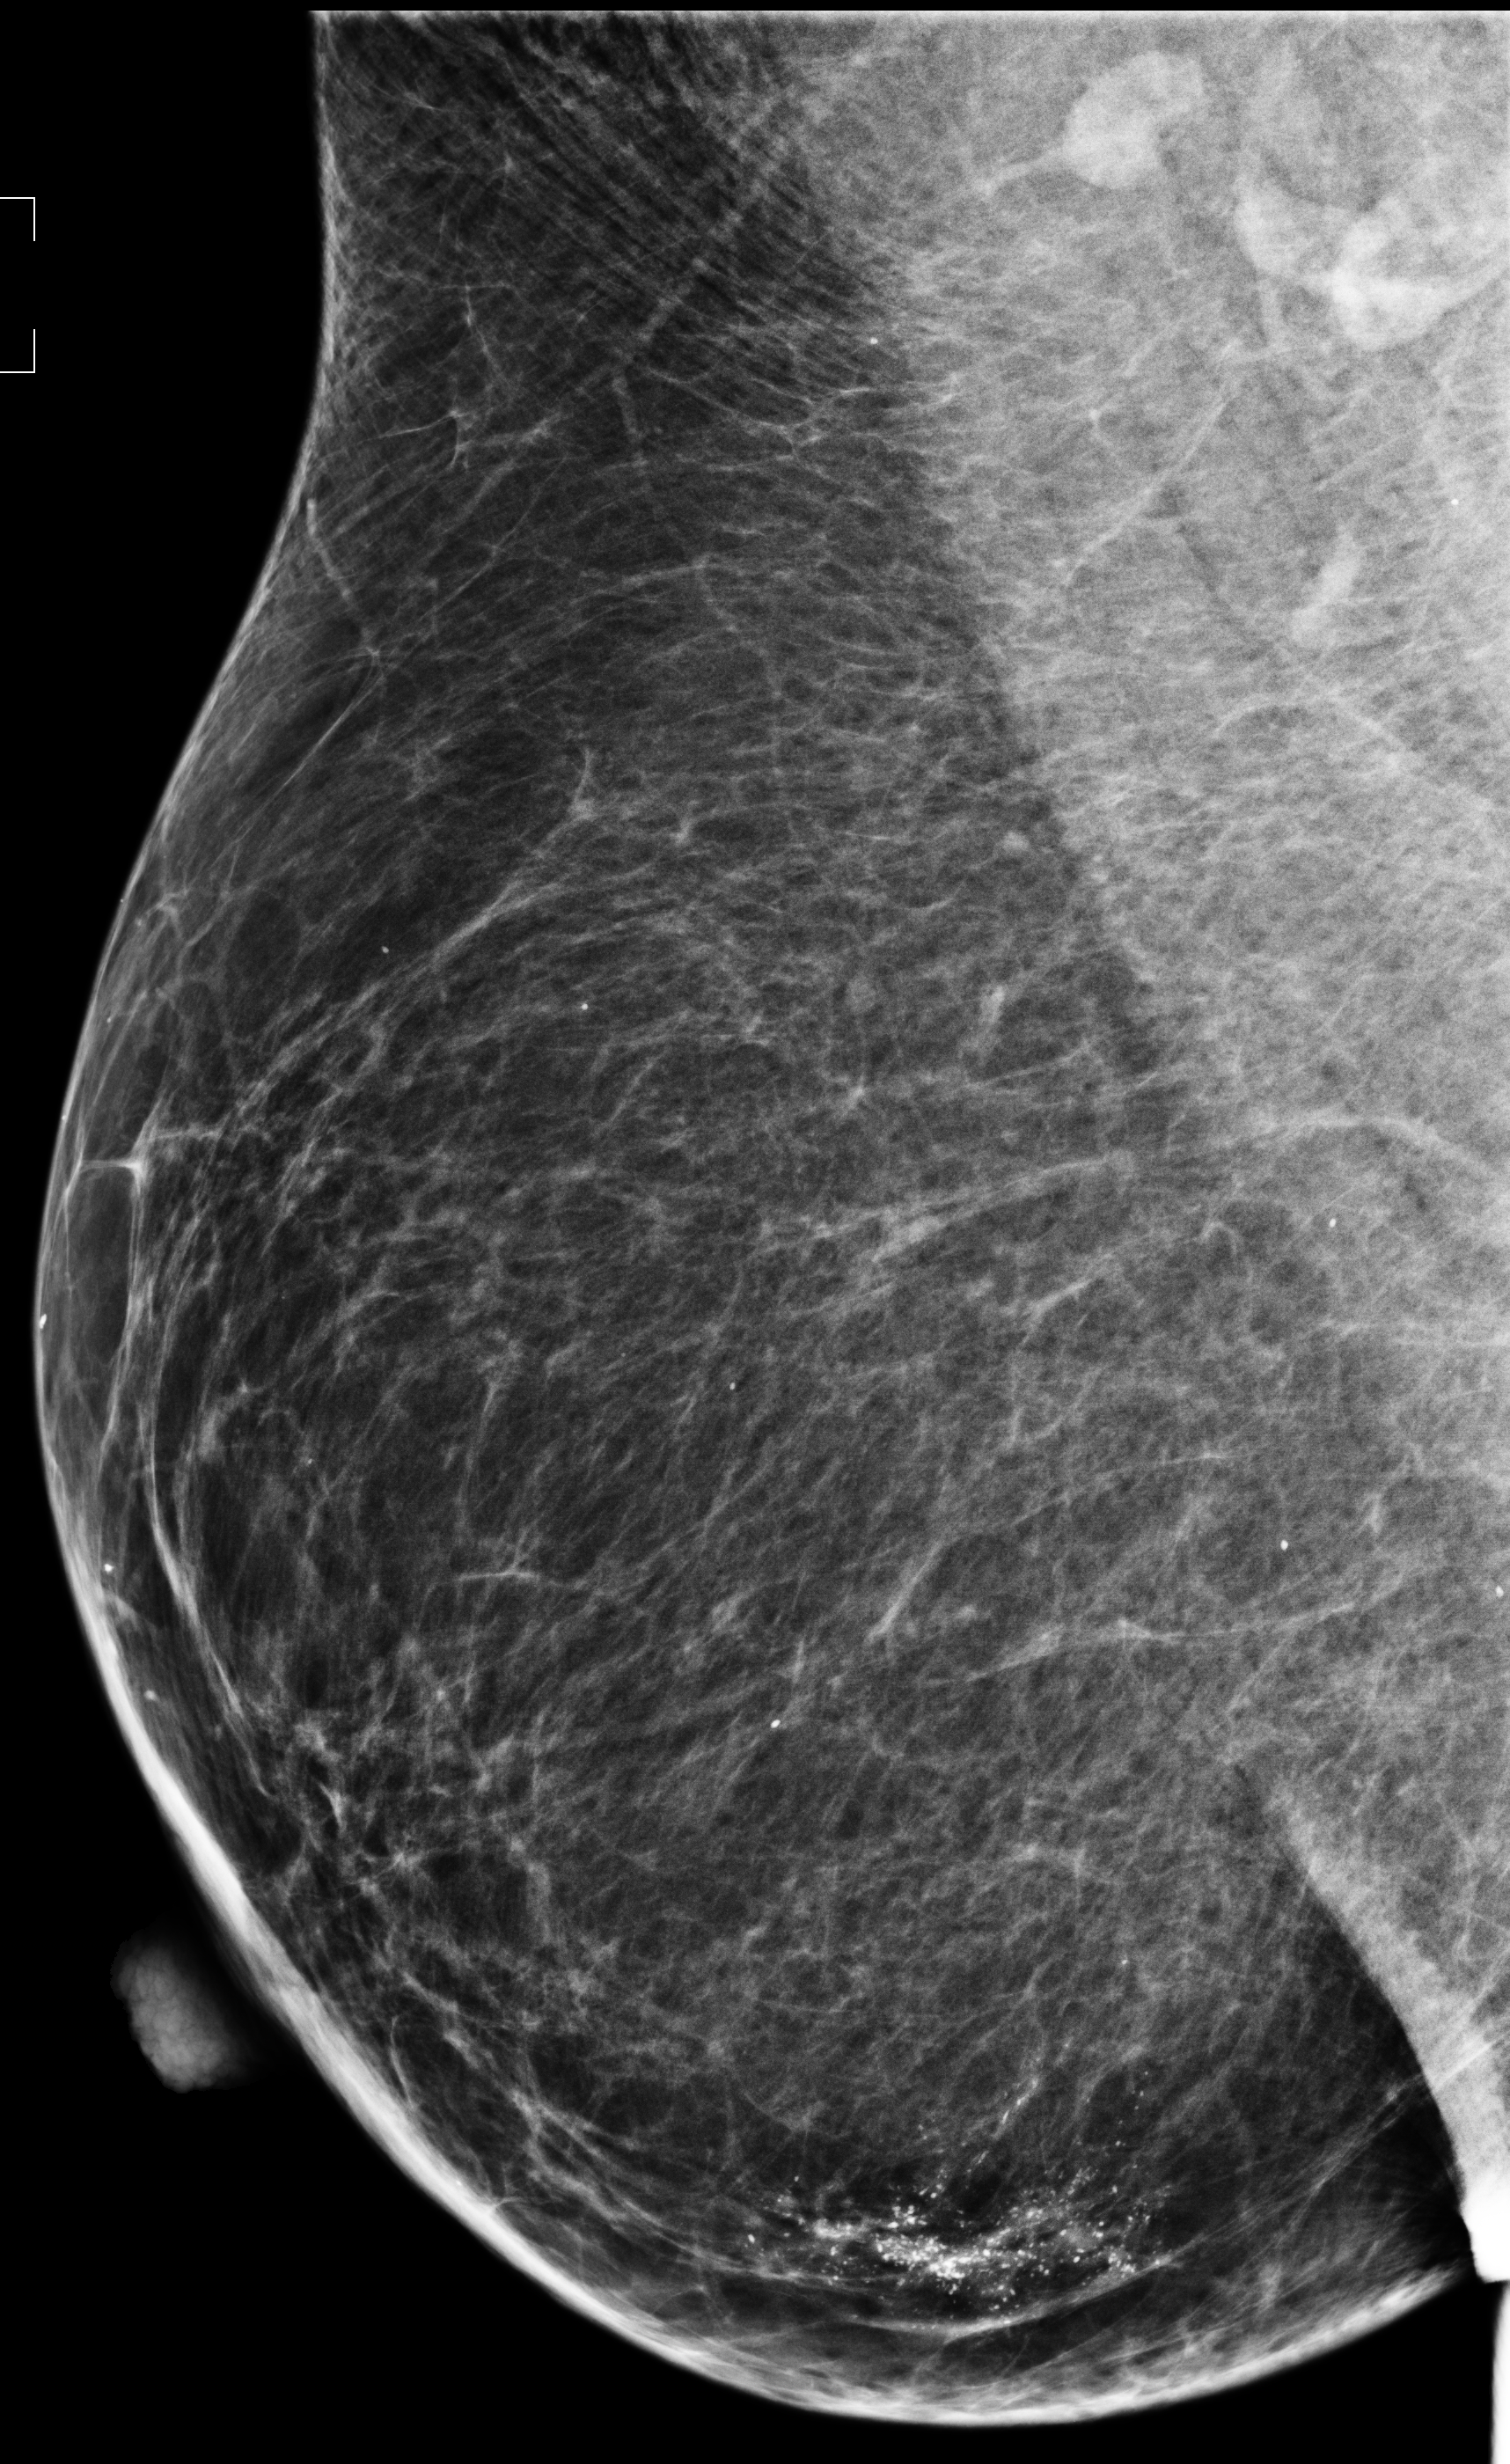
Examination: mammography. Right breast, mediolateral oblique (MLO) view.
Mammography unit: Hologic.
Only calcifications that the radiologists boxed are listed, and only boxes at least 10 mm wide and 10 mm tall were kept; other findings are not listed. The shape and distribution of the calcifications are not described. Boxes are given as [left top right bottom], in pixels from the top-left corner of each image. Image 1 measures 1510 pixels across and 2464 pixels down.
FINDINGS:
Calcifications are marked in image 1 (one box): [692 2043 1235 2343].
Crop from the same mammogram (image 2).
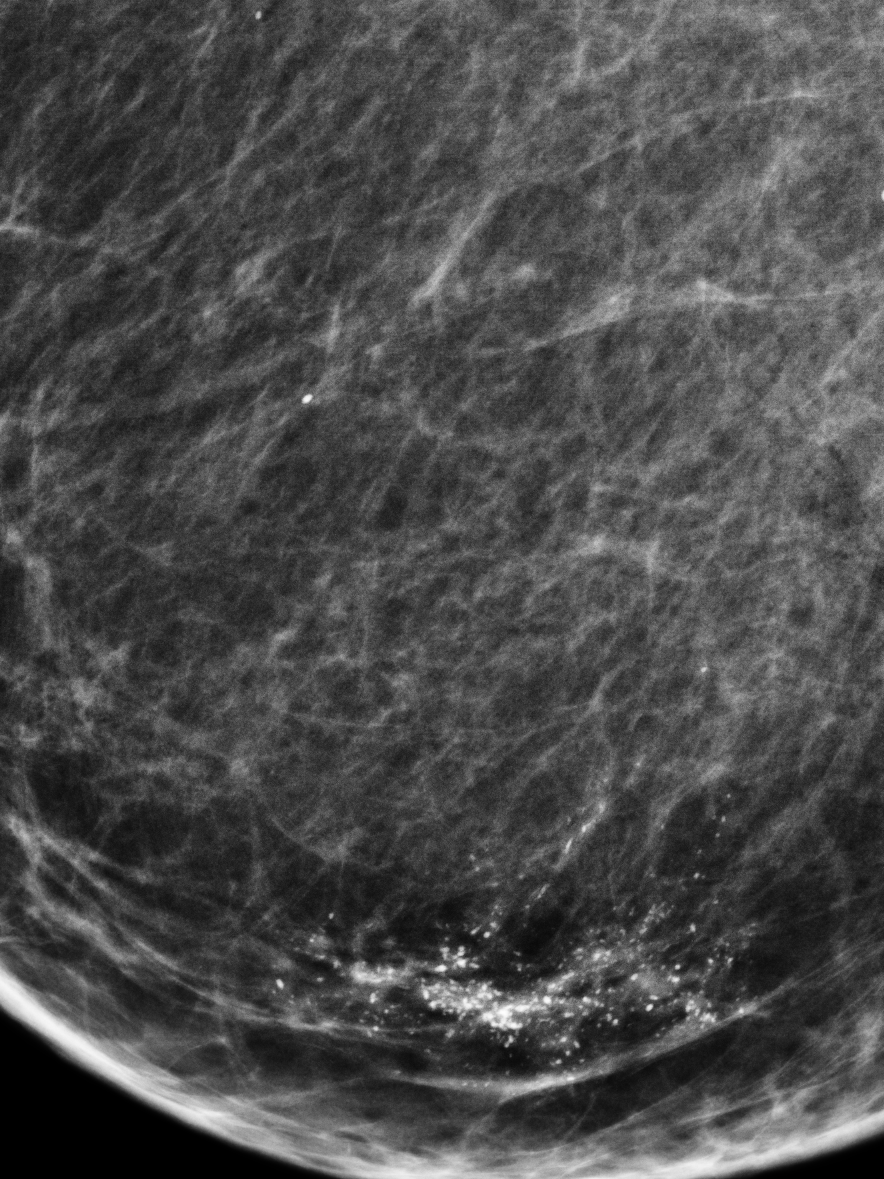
Calcifications are marked in image 2 (one box): [212 762 830 1103].